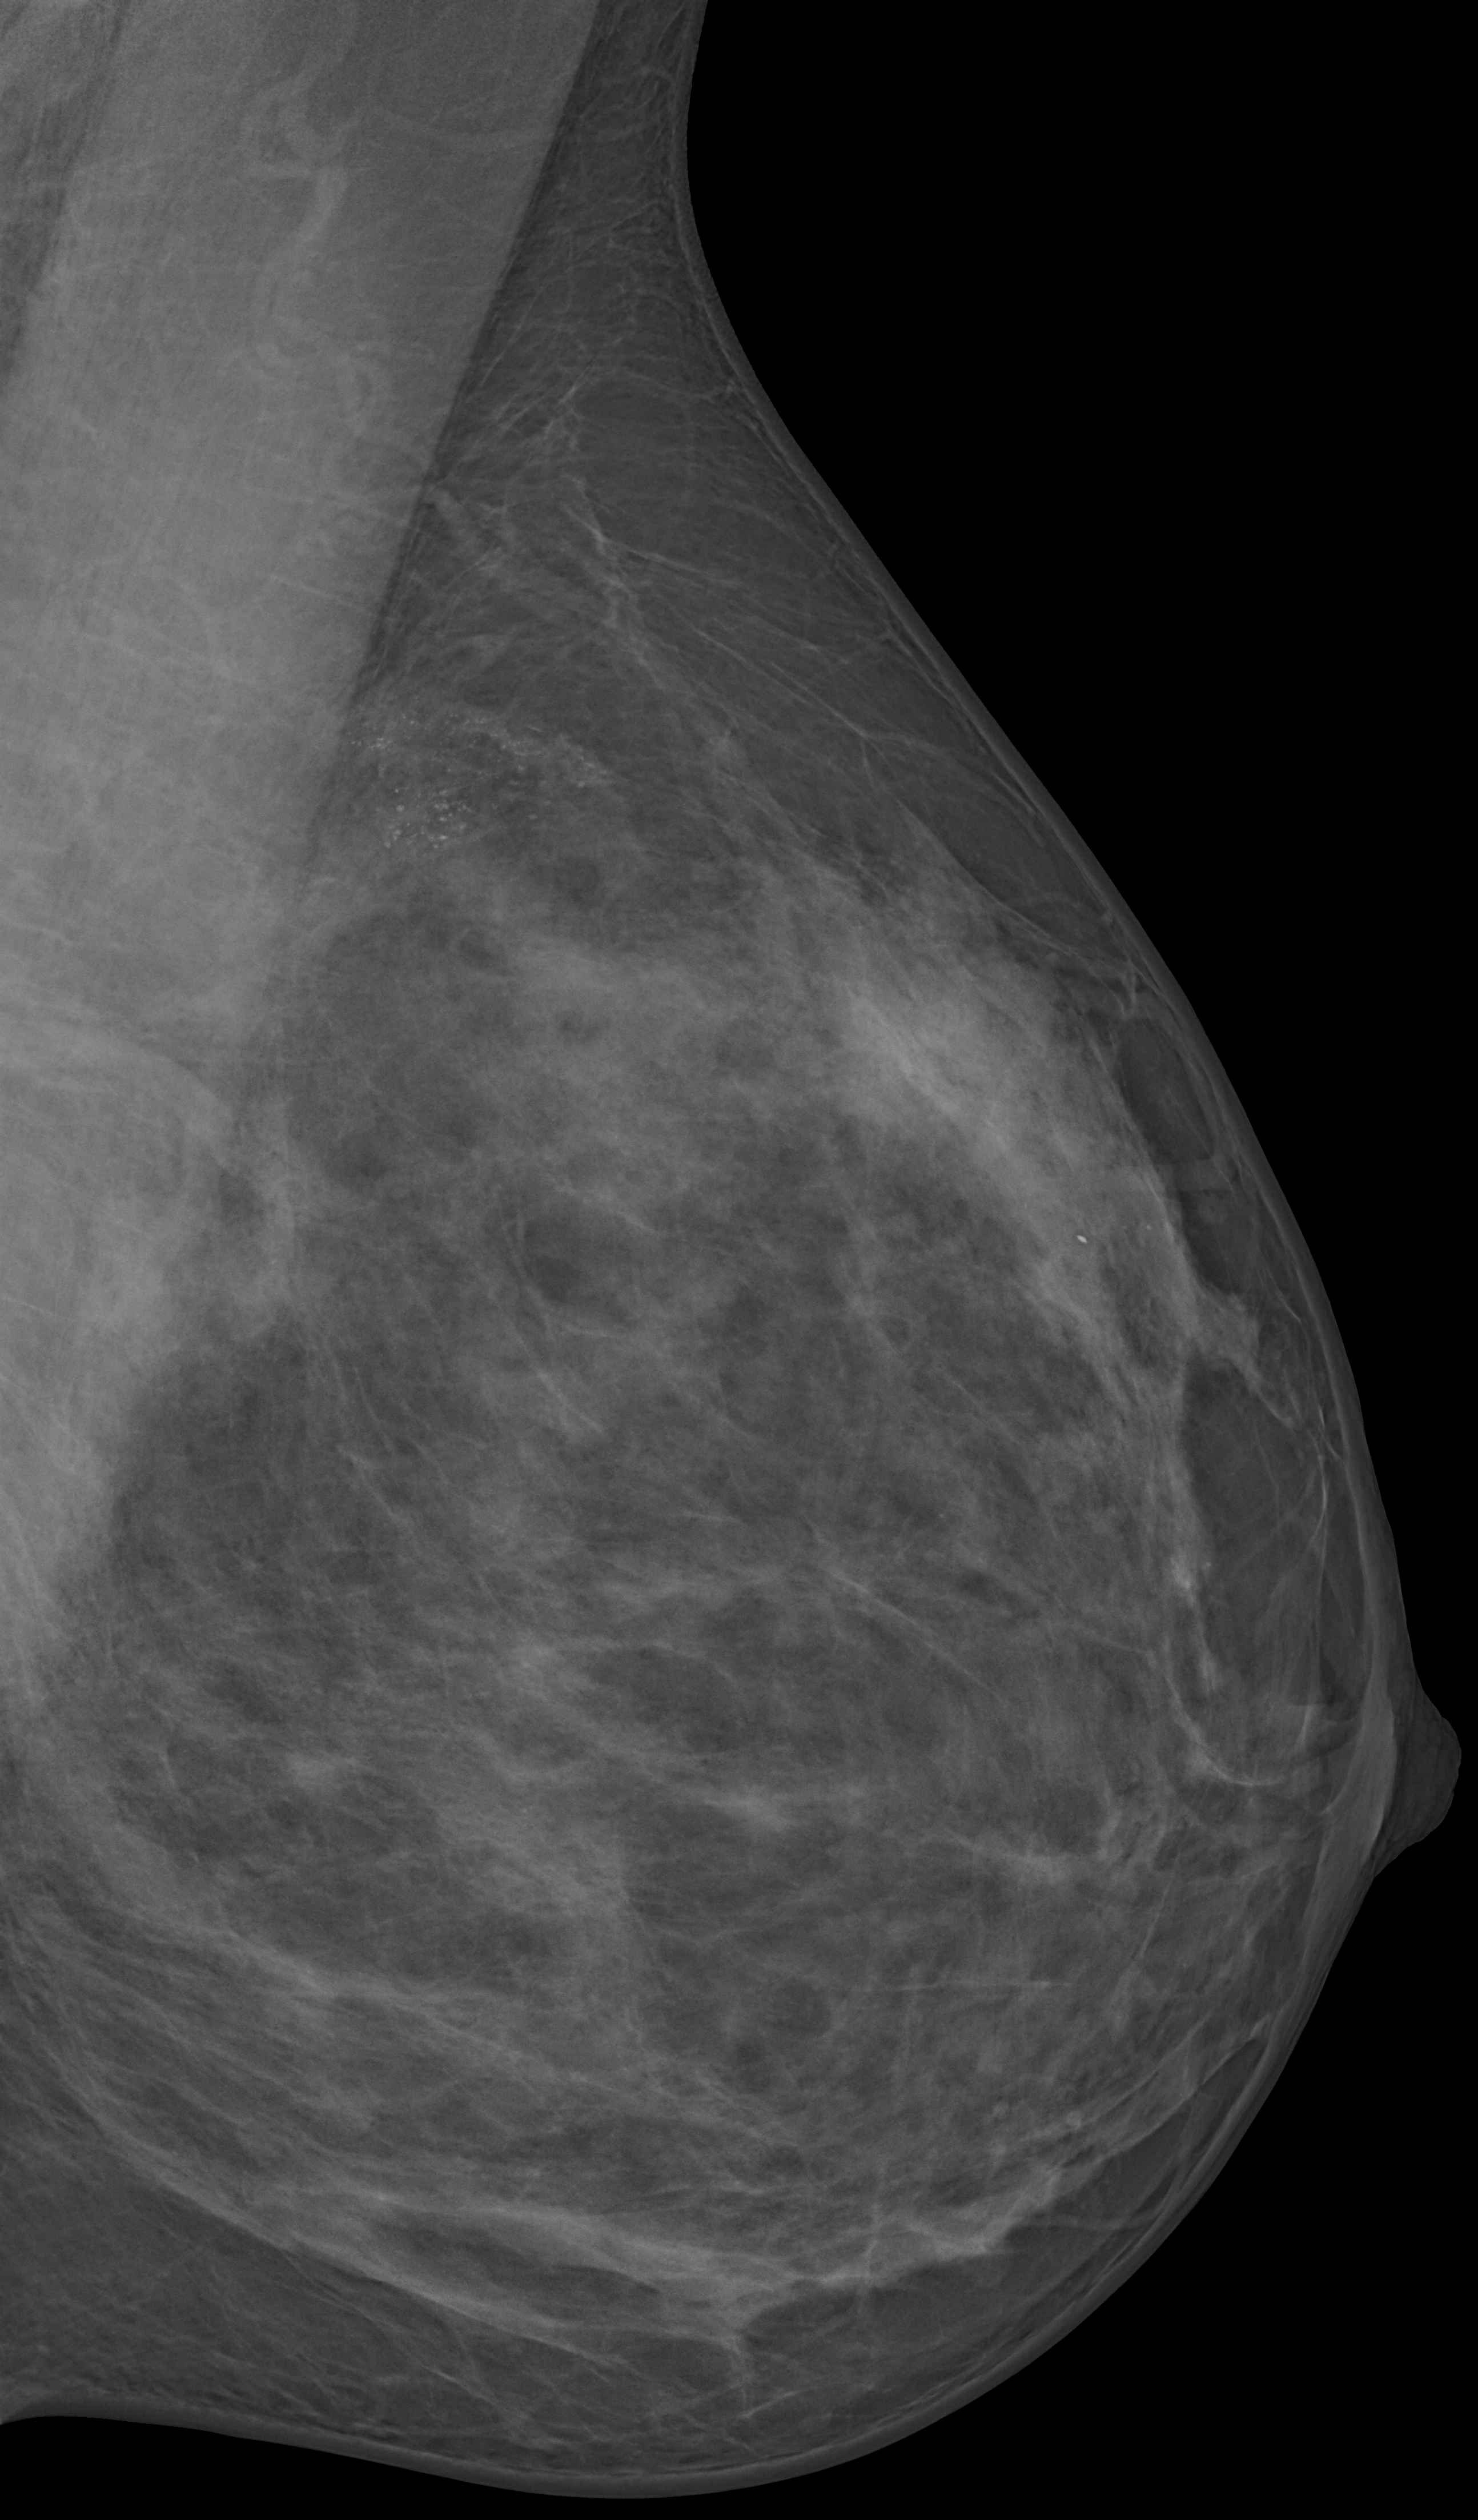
Mediolateral oblique (MLO) view, left breast, digital mammogram.
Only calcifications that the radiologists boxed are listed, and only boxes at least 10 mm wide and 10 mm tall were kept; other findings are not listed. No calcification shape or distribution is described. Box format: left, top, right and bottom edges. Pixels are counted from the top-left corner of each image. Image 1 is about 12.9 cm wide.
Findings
Microcalcifications are marked in image 1 (one box): (left=308, top=683, right=624, bottom=868).
Size of the box: about 28 x 16 mm (width x height).
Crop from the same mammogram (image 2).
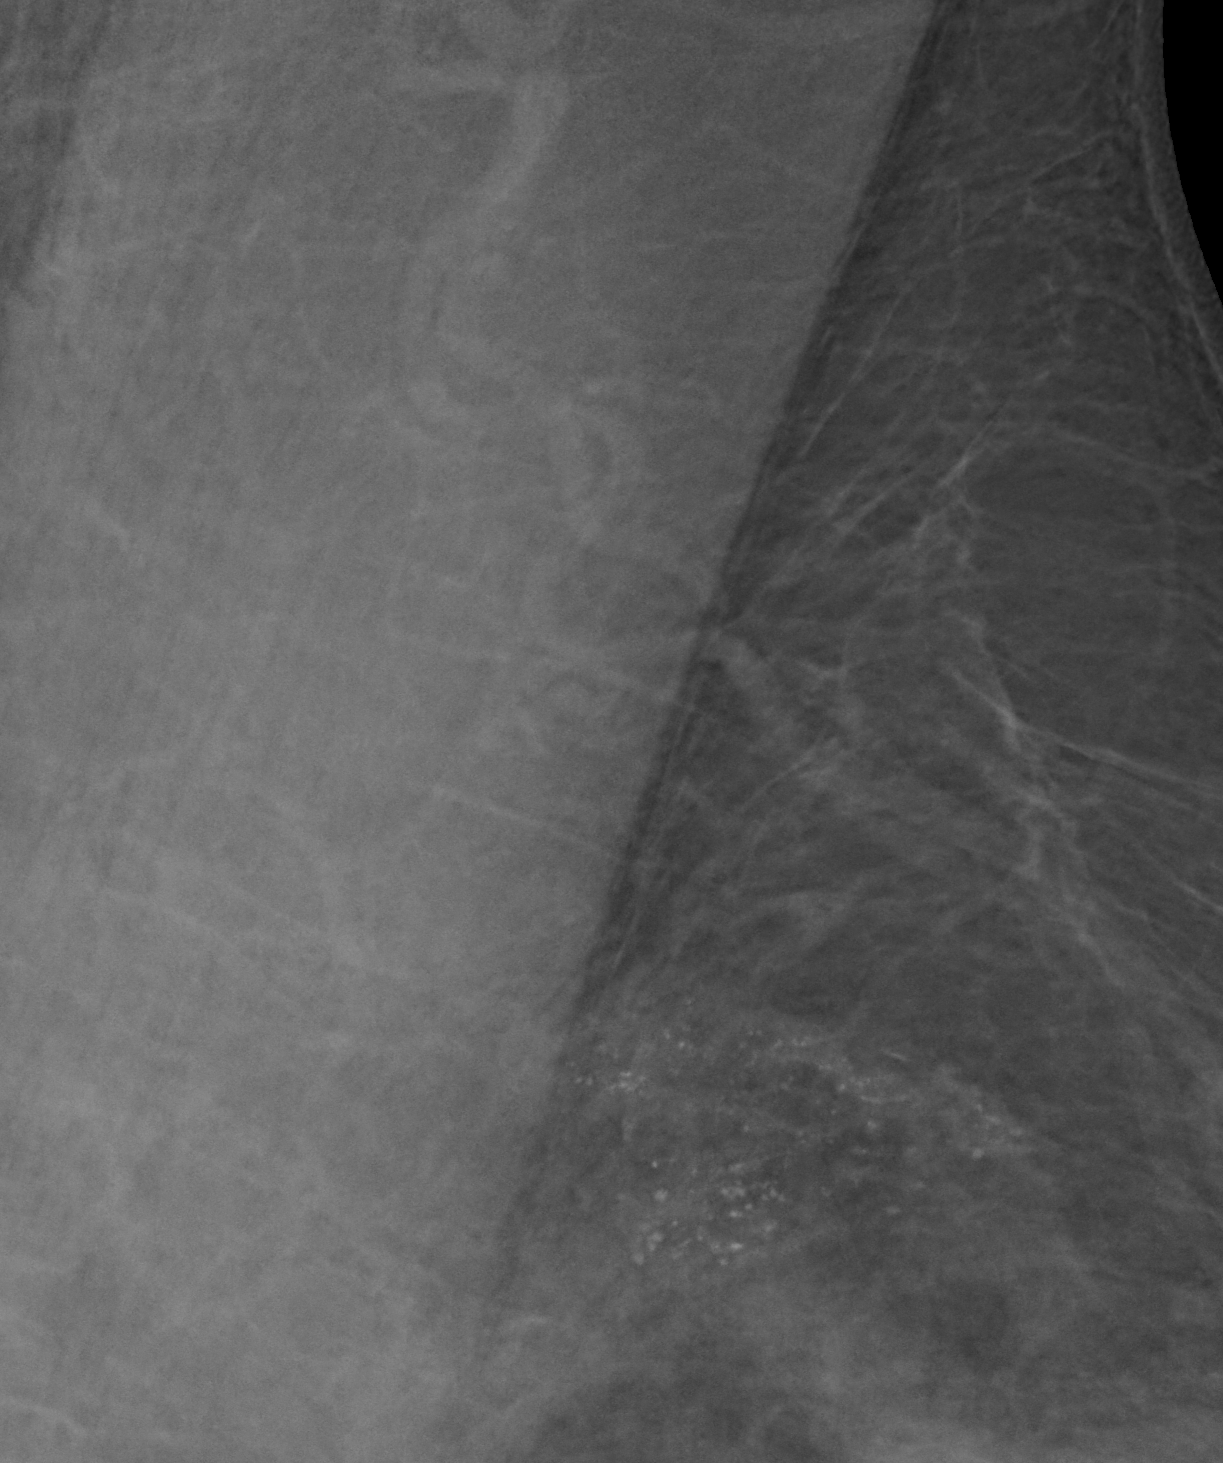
Within this crop (image 2) the box around the marked calcifications lies at (left=500, top=975, right=1052, bottom=1299).